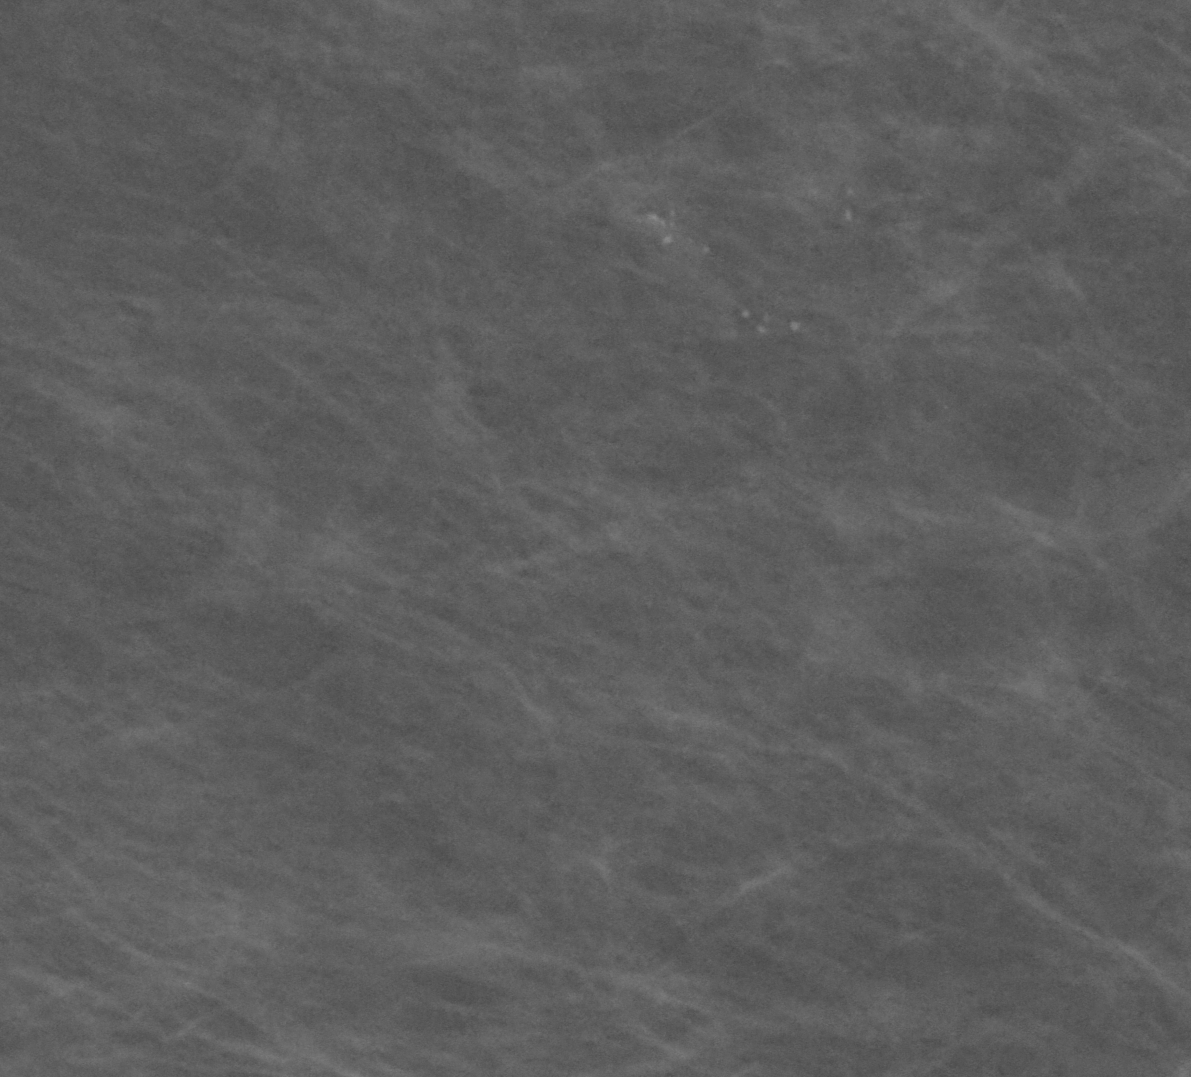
Cropped detail of a digital mammogram.
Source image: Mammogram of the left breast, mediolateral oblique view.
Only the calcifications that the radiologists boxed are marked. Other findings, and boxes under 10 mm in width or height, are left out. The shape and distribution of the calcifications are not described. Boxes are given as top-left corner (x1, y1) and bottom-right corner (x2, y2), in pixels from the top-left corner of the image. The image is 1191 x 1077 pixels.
In the image, one box marks microcalcifications, at {"x1": 583, "y1": 157, "x2": 874, "y2": 373}.